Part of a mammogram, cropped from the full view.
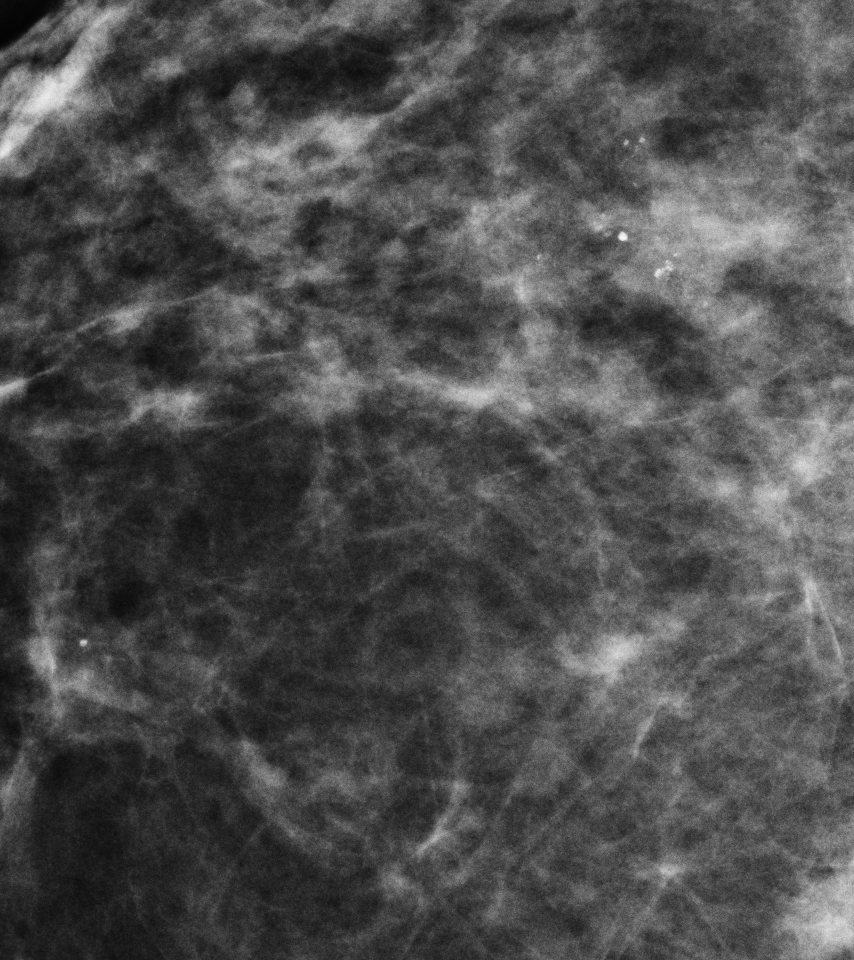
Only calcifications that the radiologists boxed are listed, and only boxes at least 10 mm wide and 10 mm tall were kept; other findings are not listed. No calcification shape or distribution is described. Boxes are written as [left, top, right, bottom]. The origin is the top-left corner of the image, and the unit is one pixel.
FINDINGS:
The radiologists marked calcifications: [506, 121, 754, 326].